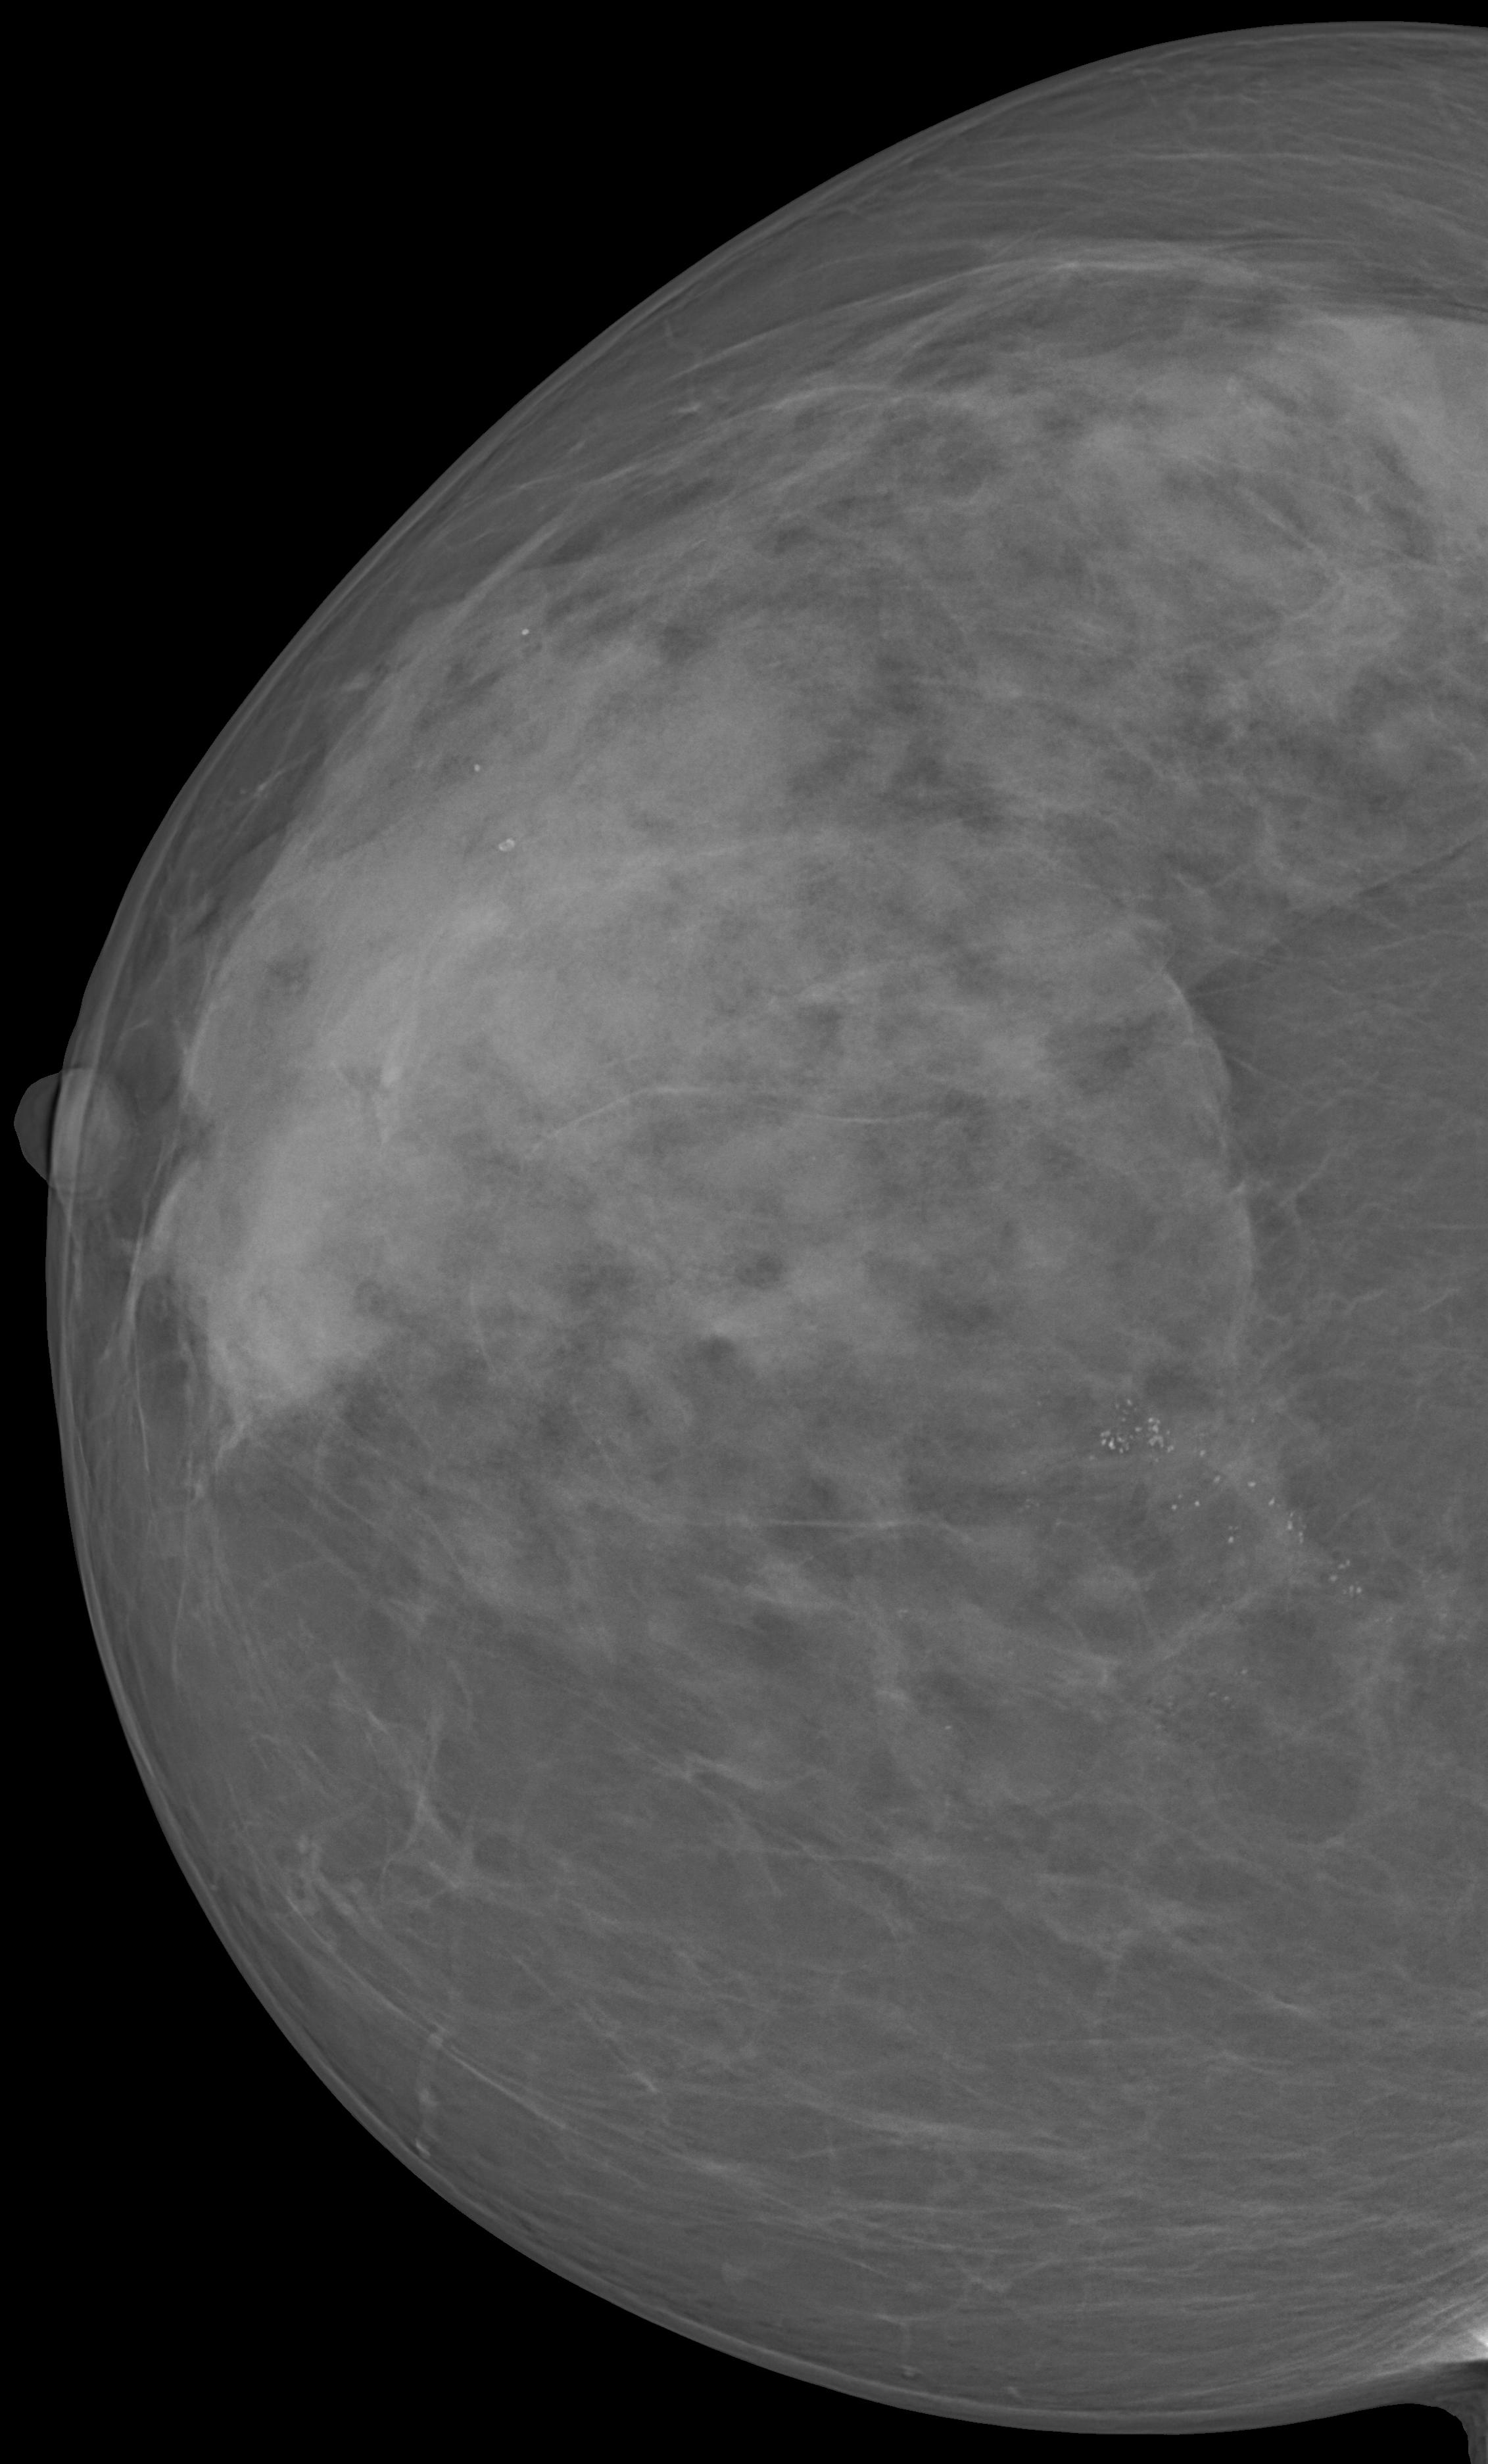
Examination: mammography. Right breast, craniocaudal (CC) view.
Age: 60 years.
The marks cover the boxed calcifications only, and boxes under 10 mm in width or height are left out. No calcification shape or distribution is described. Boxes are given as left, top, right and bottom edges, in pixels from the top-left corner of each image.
{"image": 1, "finding": "microcalcifications", "boxes": [{"left": 1047, "top": 1381, "right": 1425, "bottom": 1716}]}
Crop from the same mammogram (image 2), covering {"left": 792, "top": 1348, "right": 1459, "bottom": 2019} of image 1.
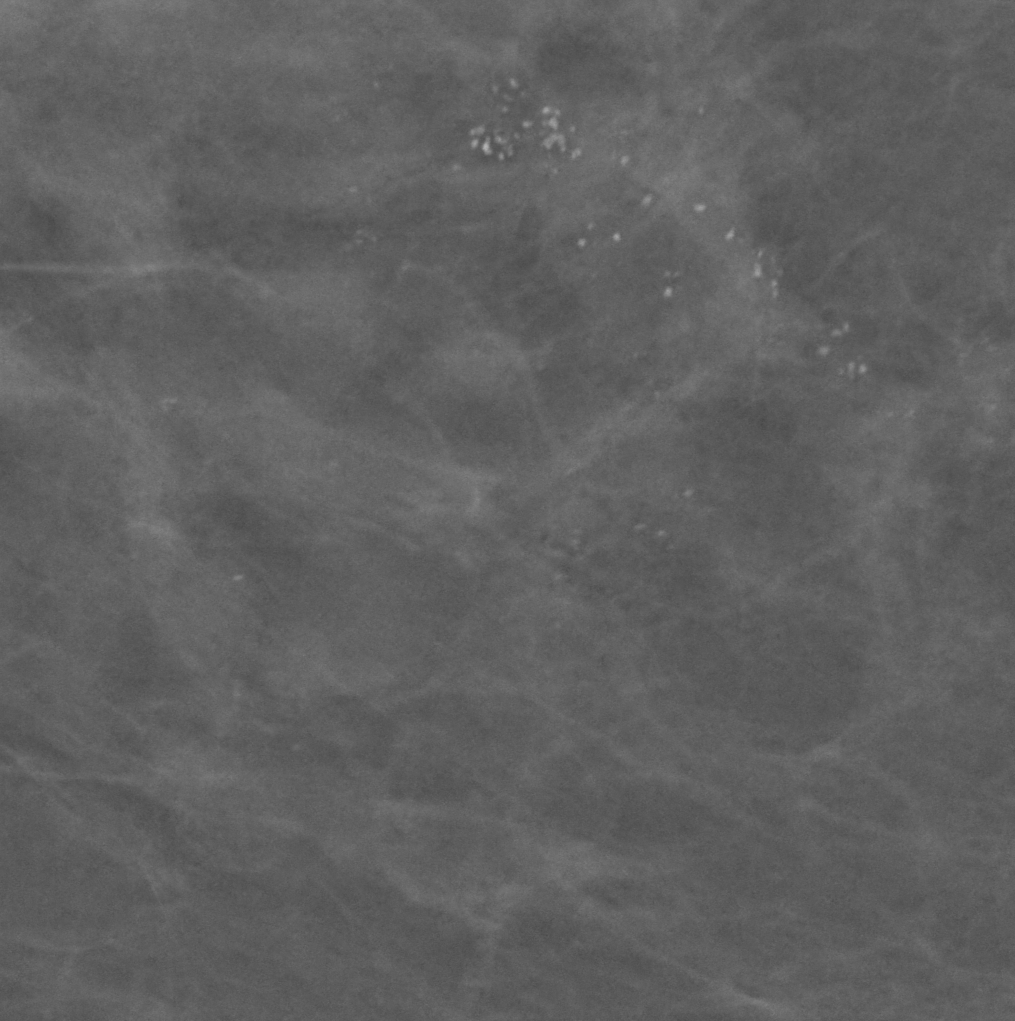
{"image": 2, "finding": "microcalcifications", "boxes": [{"left": 389, "top": 51, "right": 963, "bottom": 560}]}